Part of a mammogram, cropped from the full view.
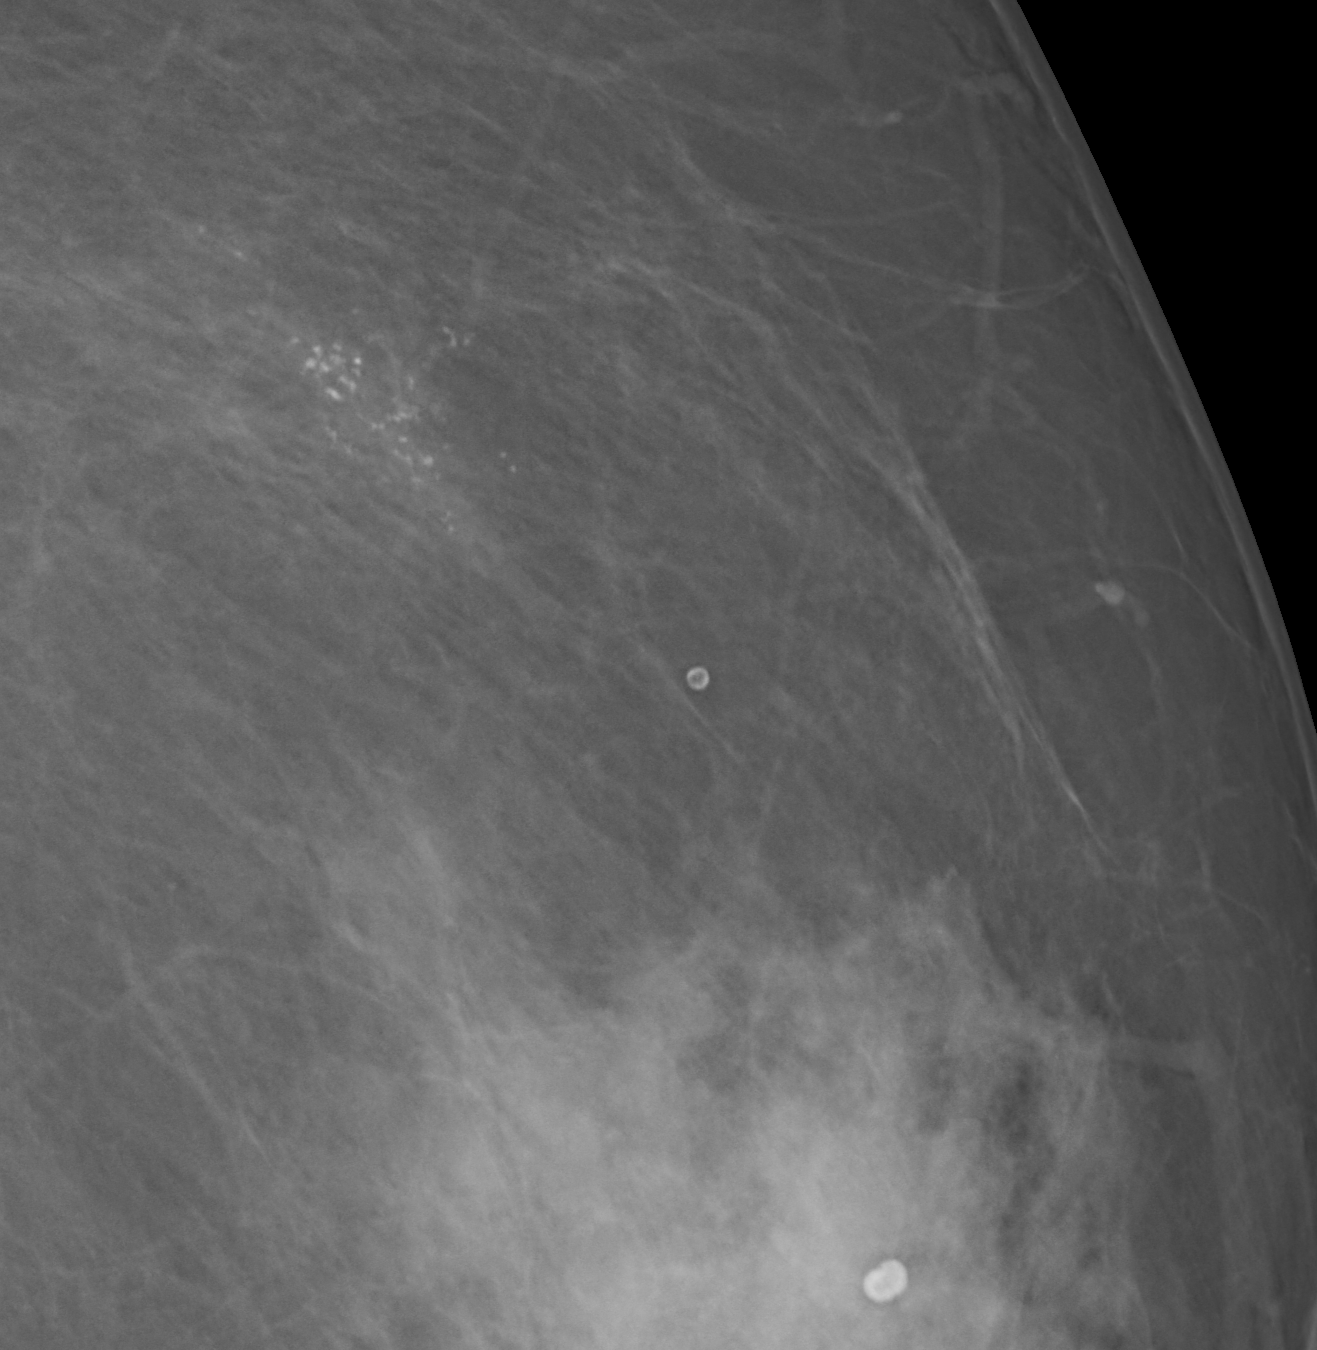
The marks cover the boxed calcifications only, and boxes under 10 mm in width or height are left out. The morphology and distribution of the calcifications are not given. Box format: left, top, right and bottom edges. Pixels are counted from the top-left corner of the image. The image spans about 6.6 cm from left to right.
Marked calcifications: (left=167, top=220, right=539, bottom=599)
Box size (width x height): about 19 x 19 mm